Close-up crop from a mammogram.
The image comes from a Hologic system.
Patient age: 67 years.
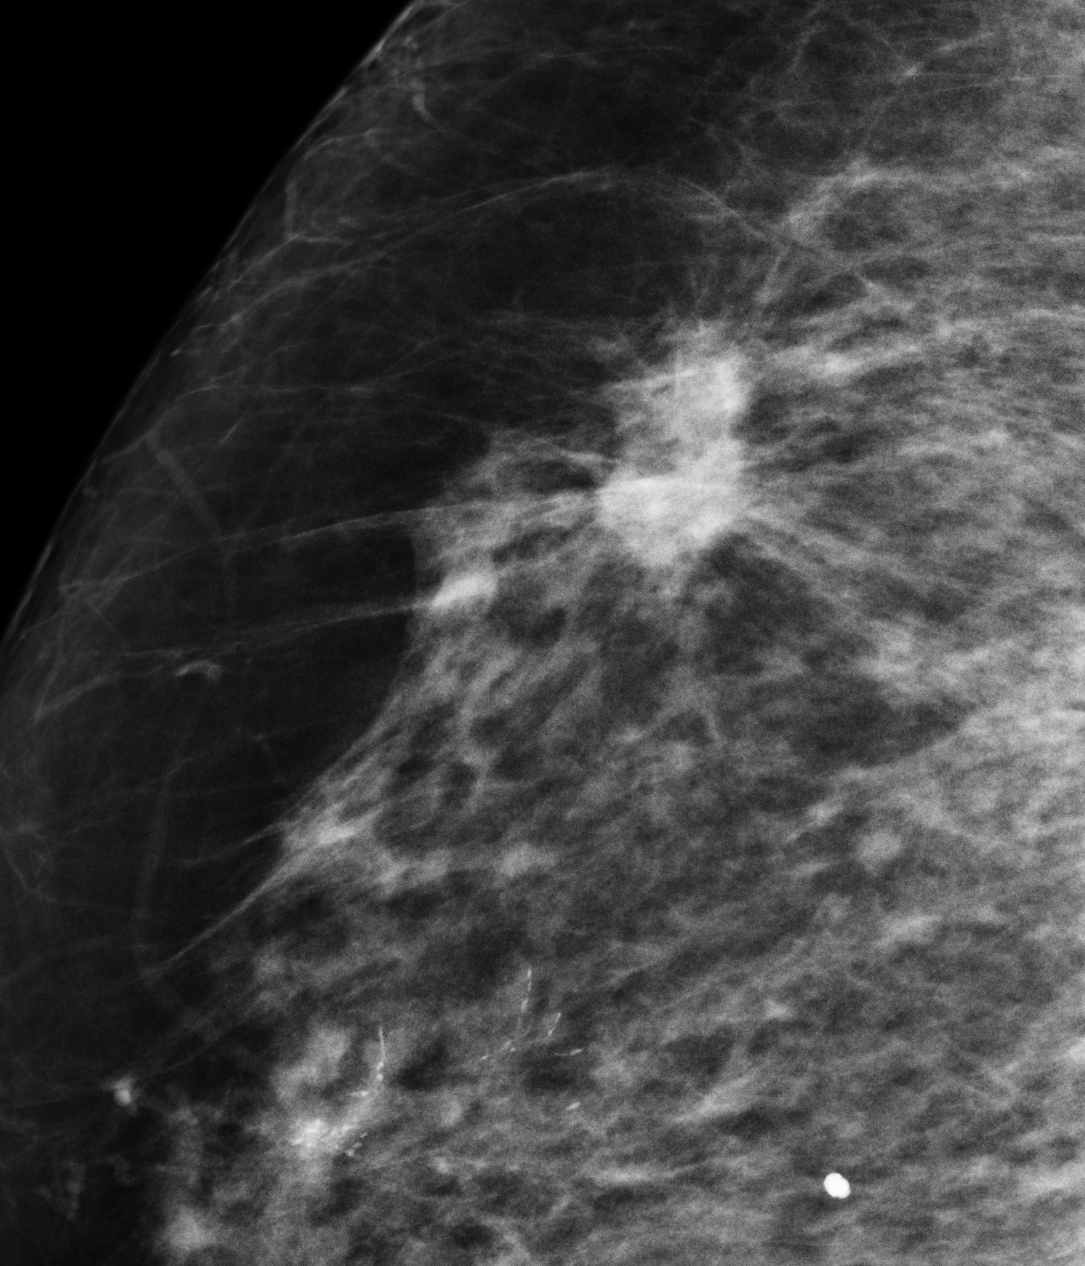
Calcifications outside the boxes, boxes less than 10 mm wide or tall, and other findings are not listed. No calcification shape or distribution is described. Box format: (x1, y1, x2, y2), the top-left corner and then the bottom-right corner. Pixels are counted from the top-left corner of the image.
Marked: microcalcifications, at (248, 949, 623, 1197).